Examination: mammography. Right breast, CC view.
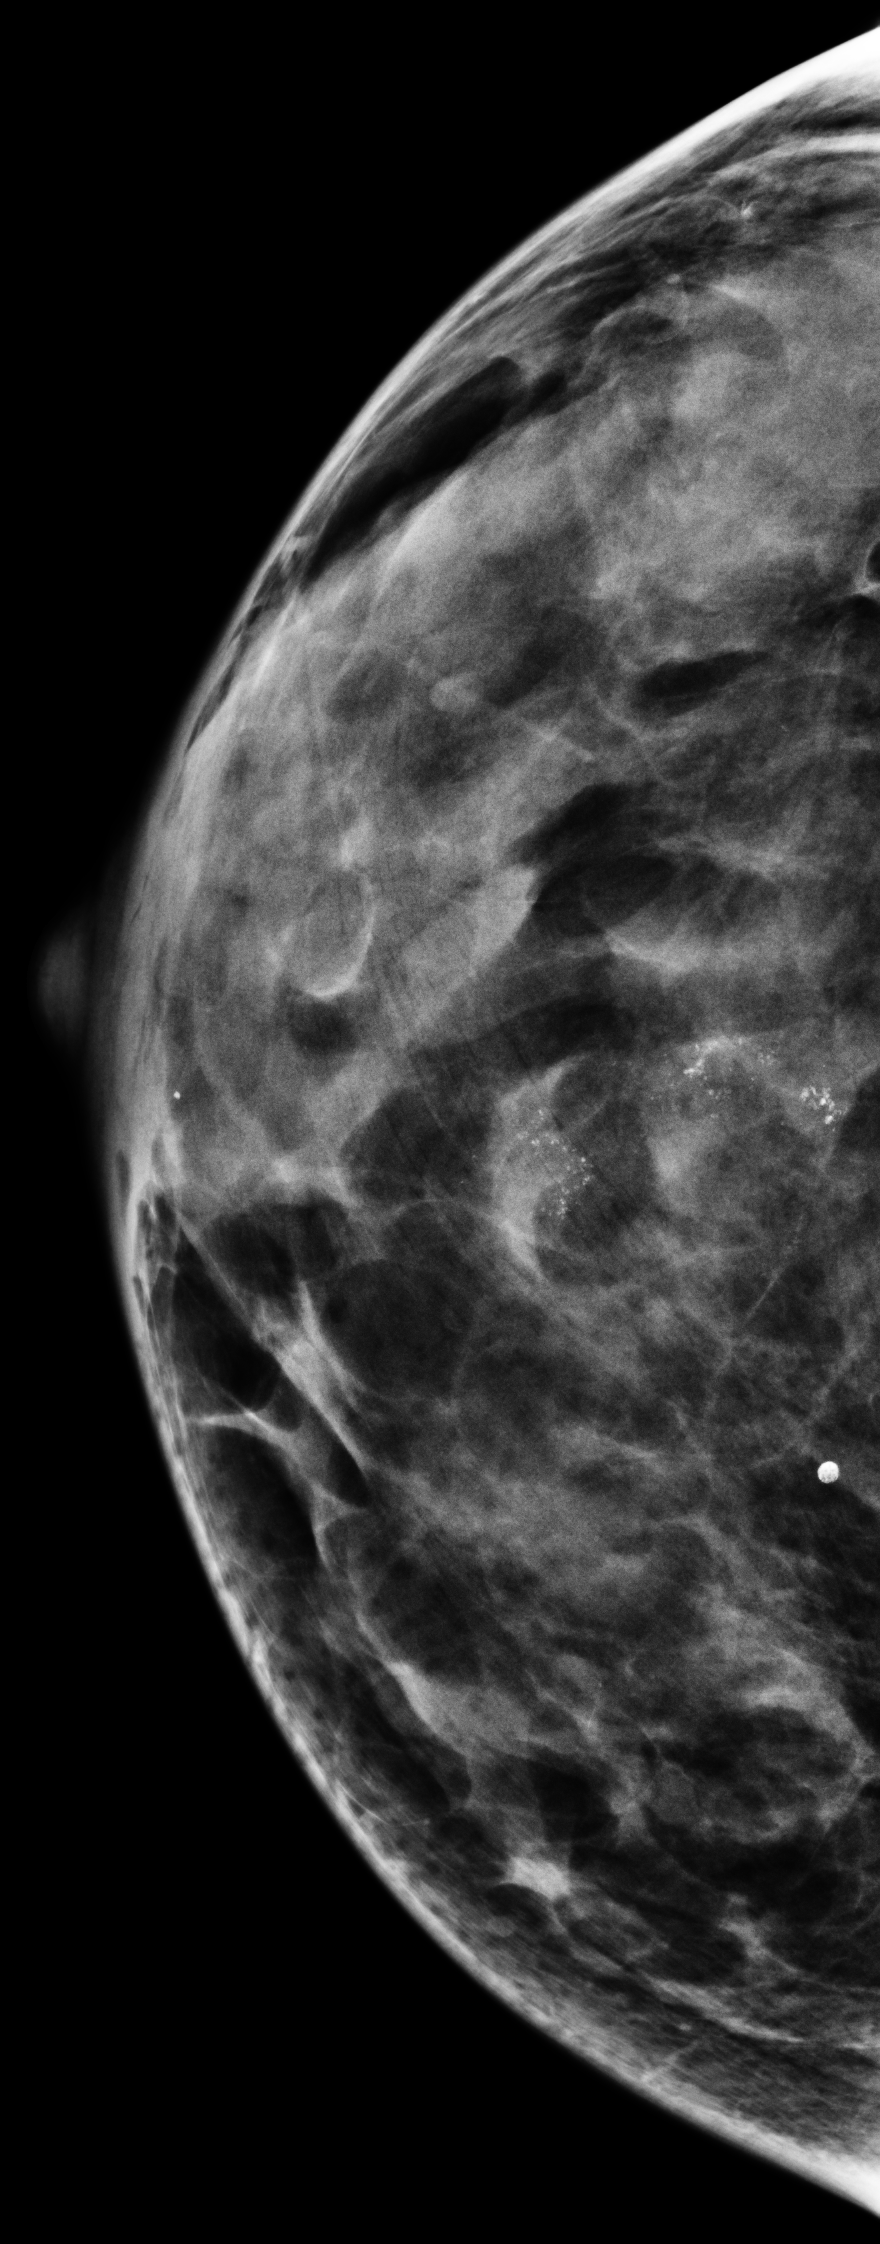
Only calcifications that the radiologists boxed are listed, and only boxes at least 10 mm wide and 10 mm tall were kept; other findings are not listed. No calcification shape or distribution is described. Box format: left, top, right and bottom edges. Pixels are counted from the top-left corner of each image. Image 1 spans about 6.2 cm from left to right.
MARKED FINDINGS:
The radiologists marked microcalcifications in image 1: {"left": 471, "top": 1046, "right": 624, "bottom": 1264} and {"left": 658, "top": 1010, "right": 852, "bottom": 1163}.
Size of the boxes: about 11 x 15 mm and 14 x 11 mm (width x height).
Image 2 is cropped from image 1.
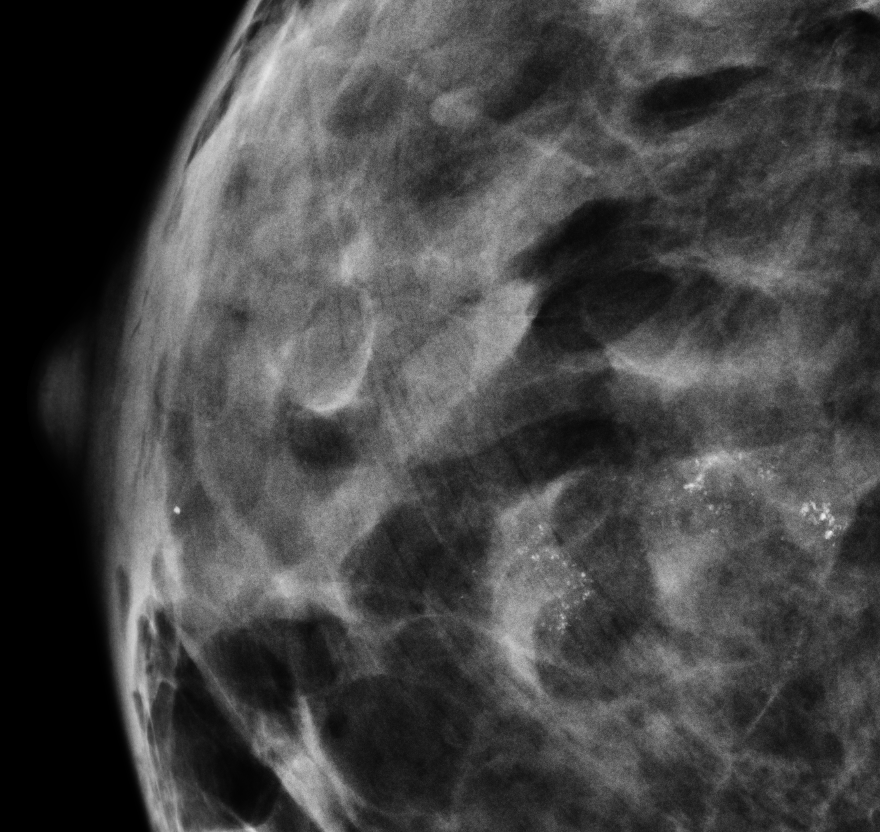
The marked calcifications lie within {"left": 471, "top": 461, "right": 624, "bottom": 679} and {"left": 658, "top": 425, "right": 852, "bottom": 578} in image 2.